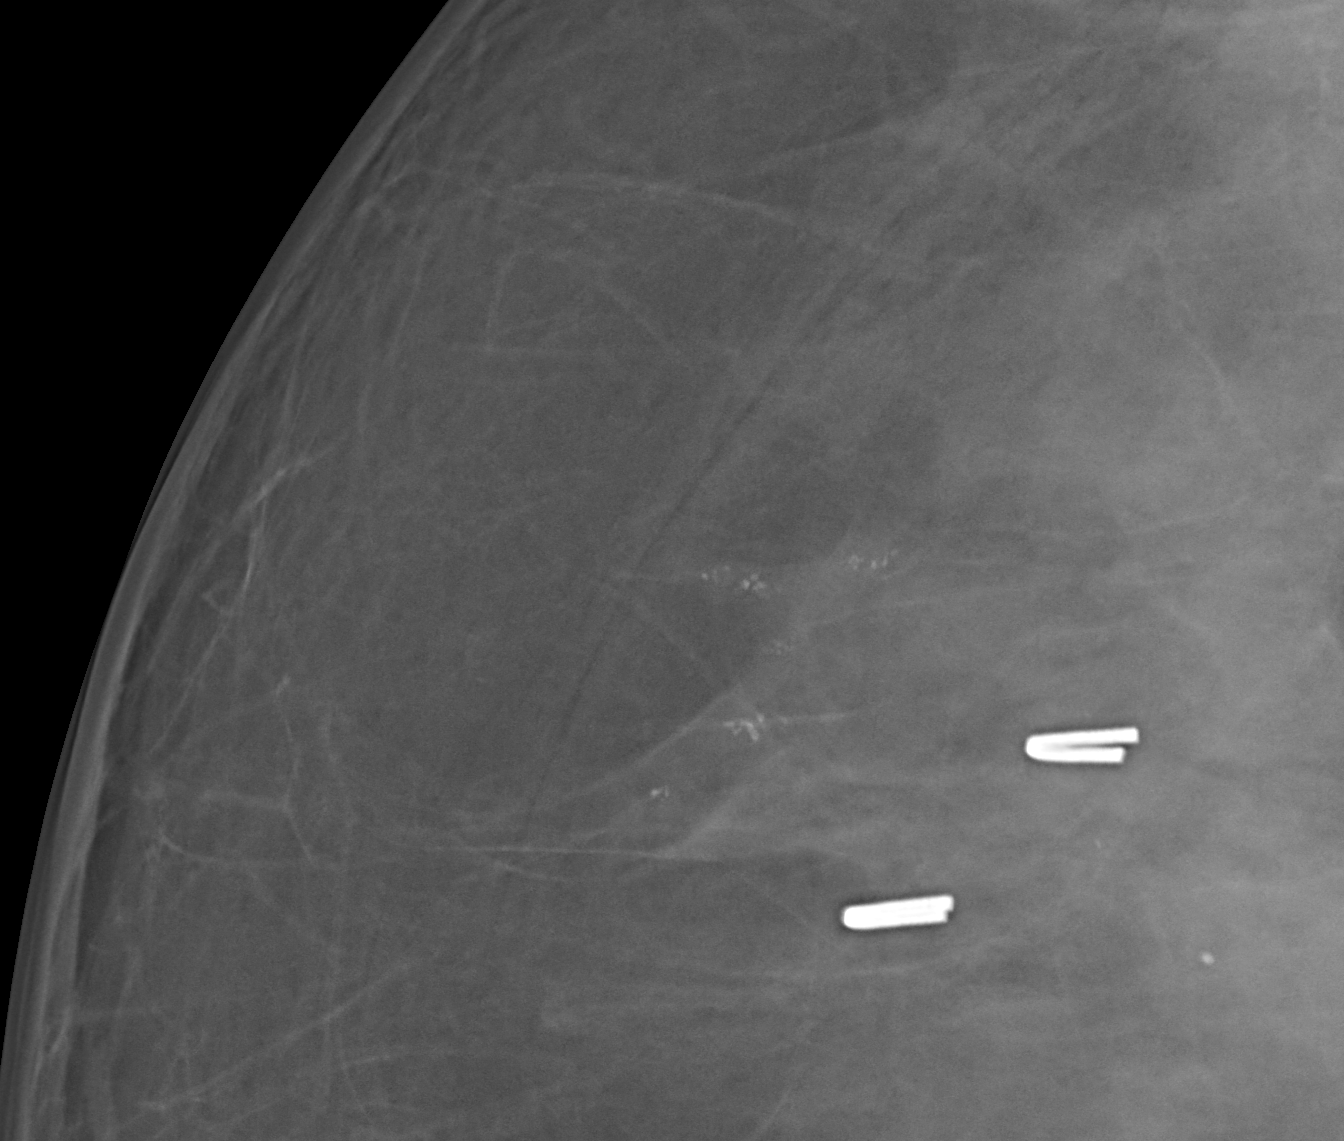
This image is cropped from a mammogram.
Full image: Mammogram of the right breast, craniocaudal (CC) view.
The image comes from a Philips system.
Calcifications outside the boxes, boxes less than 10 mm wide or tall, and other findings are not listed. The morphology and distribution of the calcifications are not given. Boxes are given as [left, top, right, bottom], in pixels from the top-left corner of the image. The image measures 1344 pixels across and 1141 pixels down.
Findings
Marked: microcalcifications, at [612, 521, 921, 826].